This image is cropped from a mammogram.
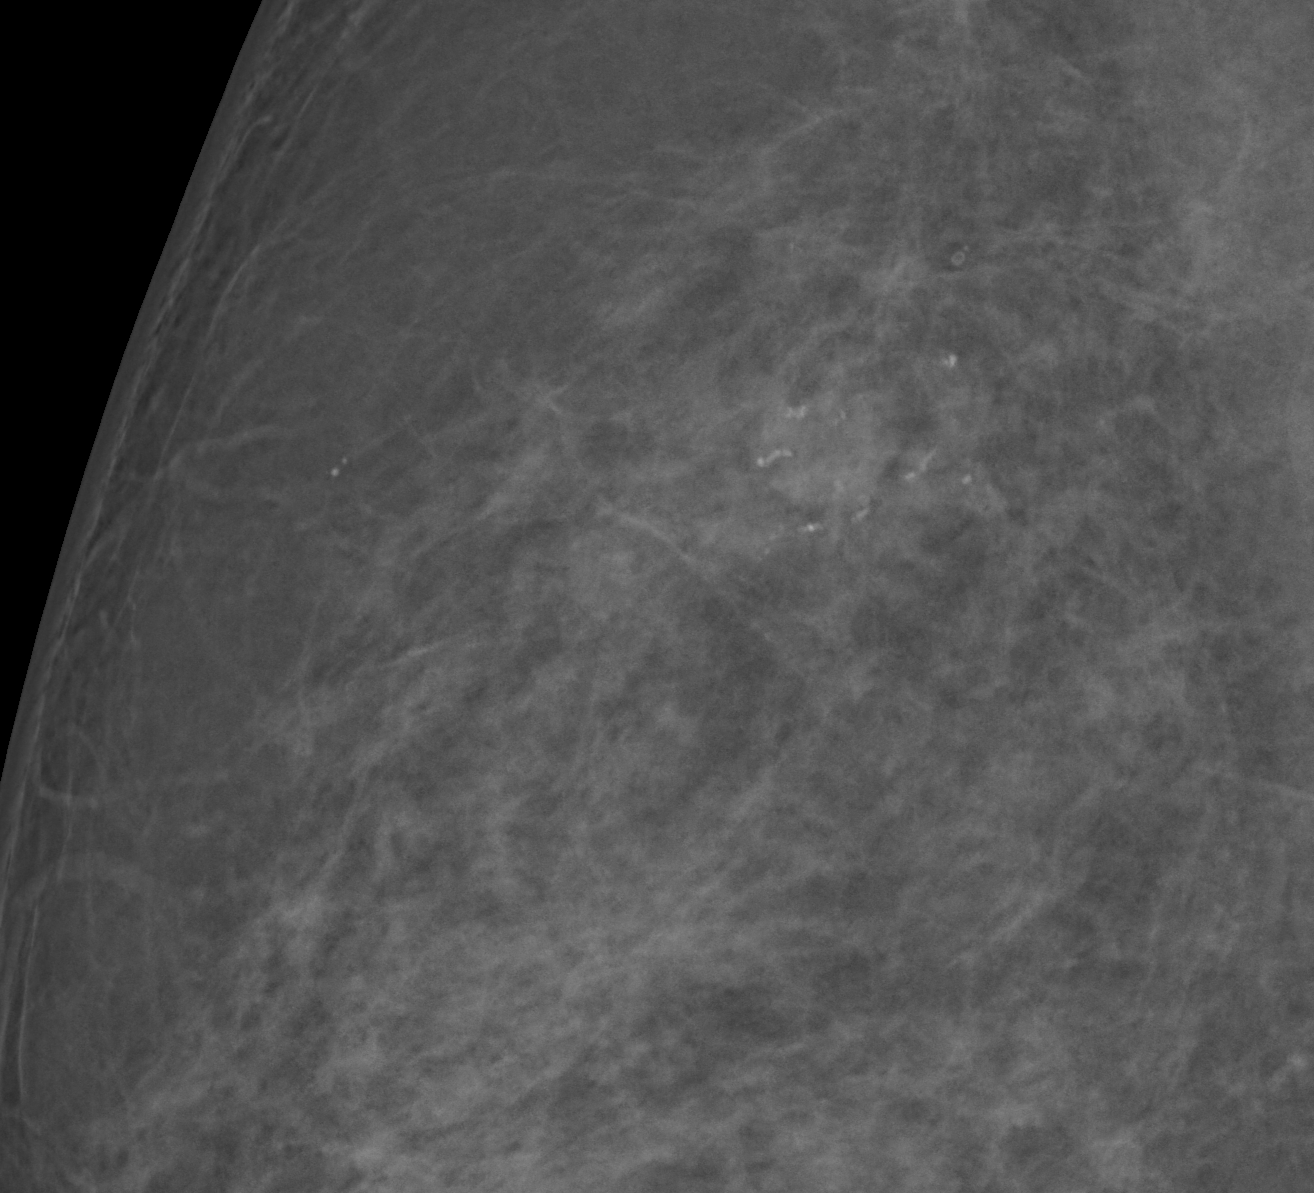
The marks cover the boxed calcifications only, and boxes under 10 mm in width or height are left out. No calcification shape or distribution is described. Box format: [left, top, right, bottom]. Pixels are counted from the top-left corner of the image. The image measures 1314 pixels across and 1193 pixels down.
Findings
Calcifications are marked (one box): [737, 346, 999, 557].